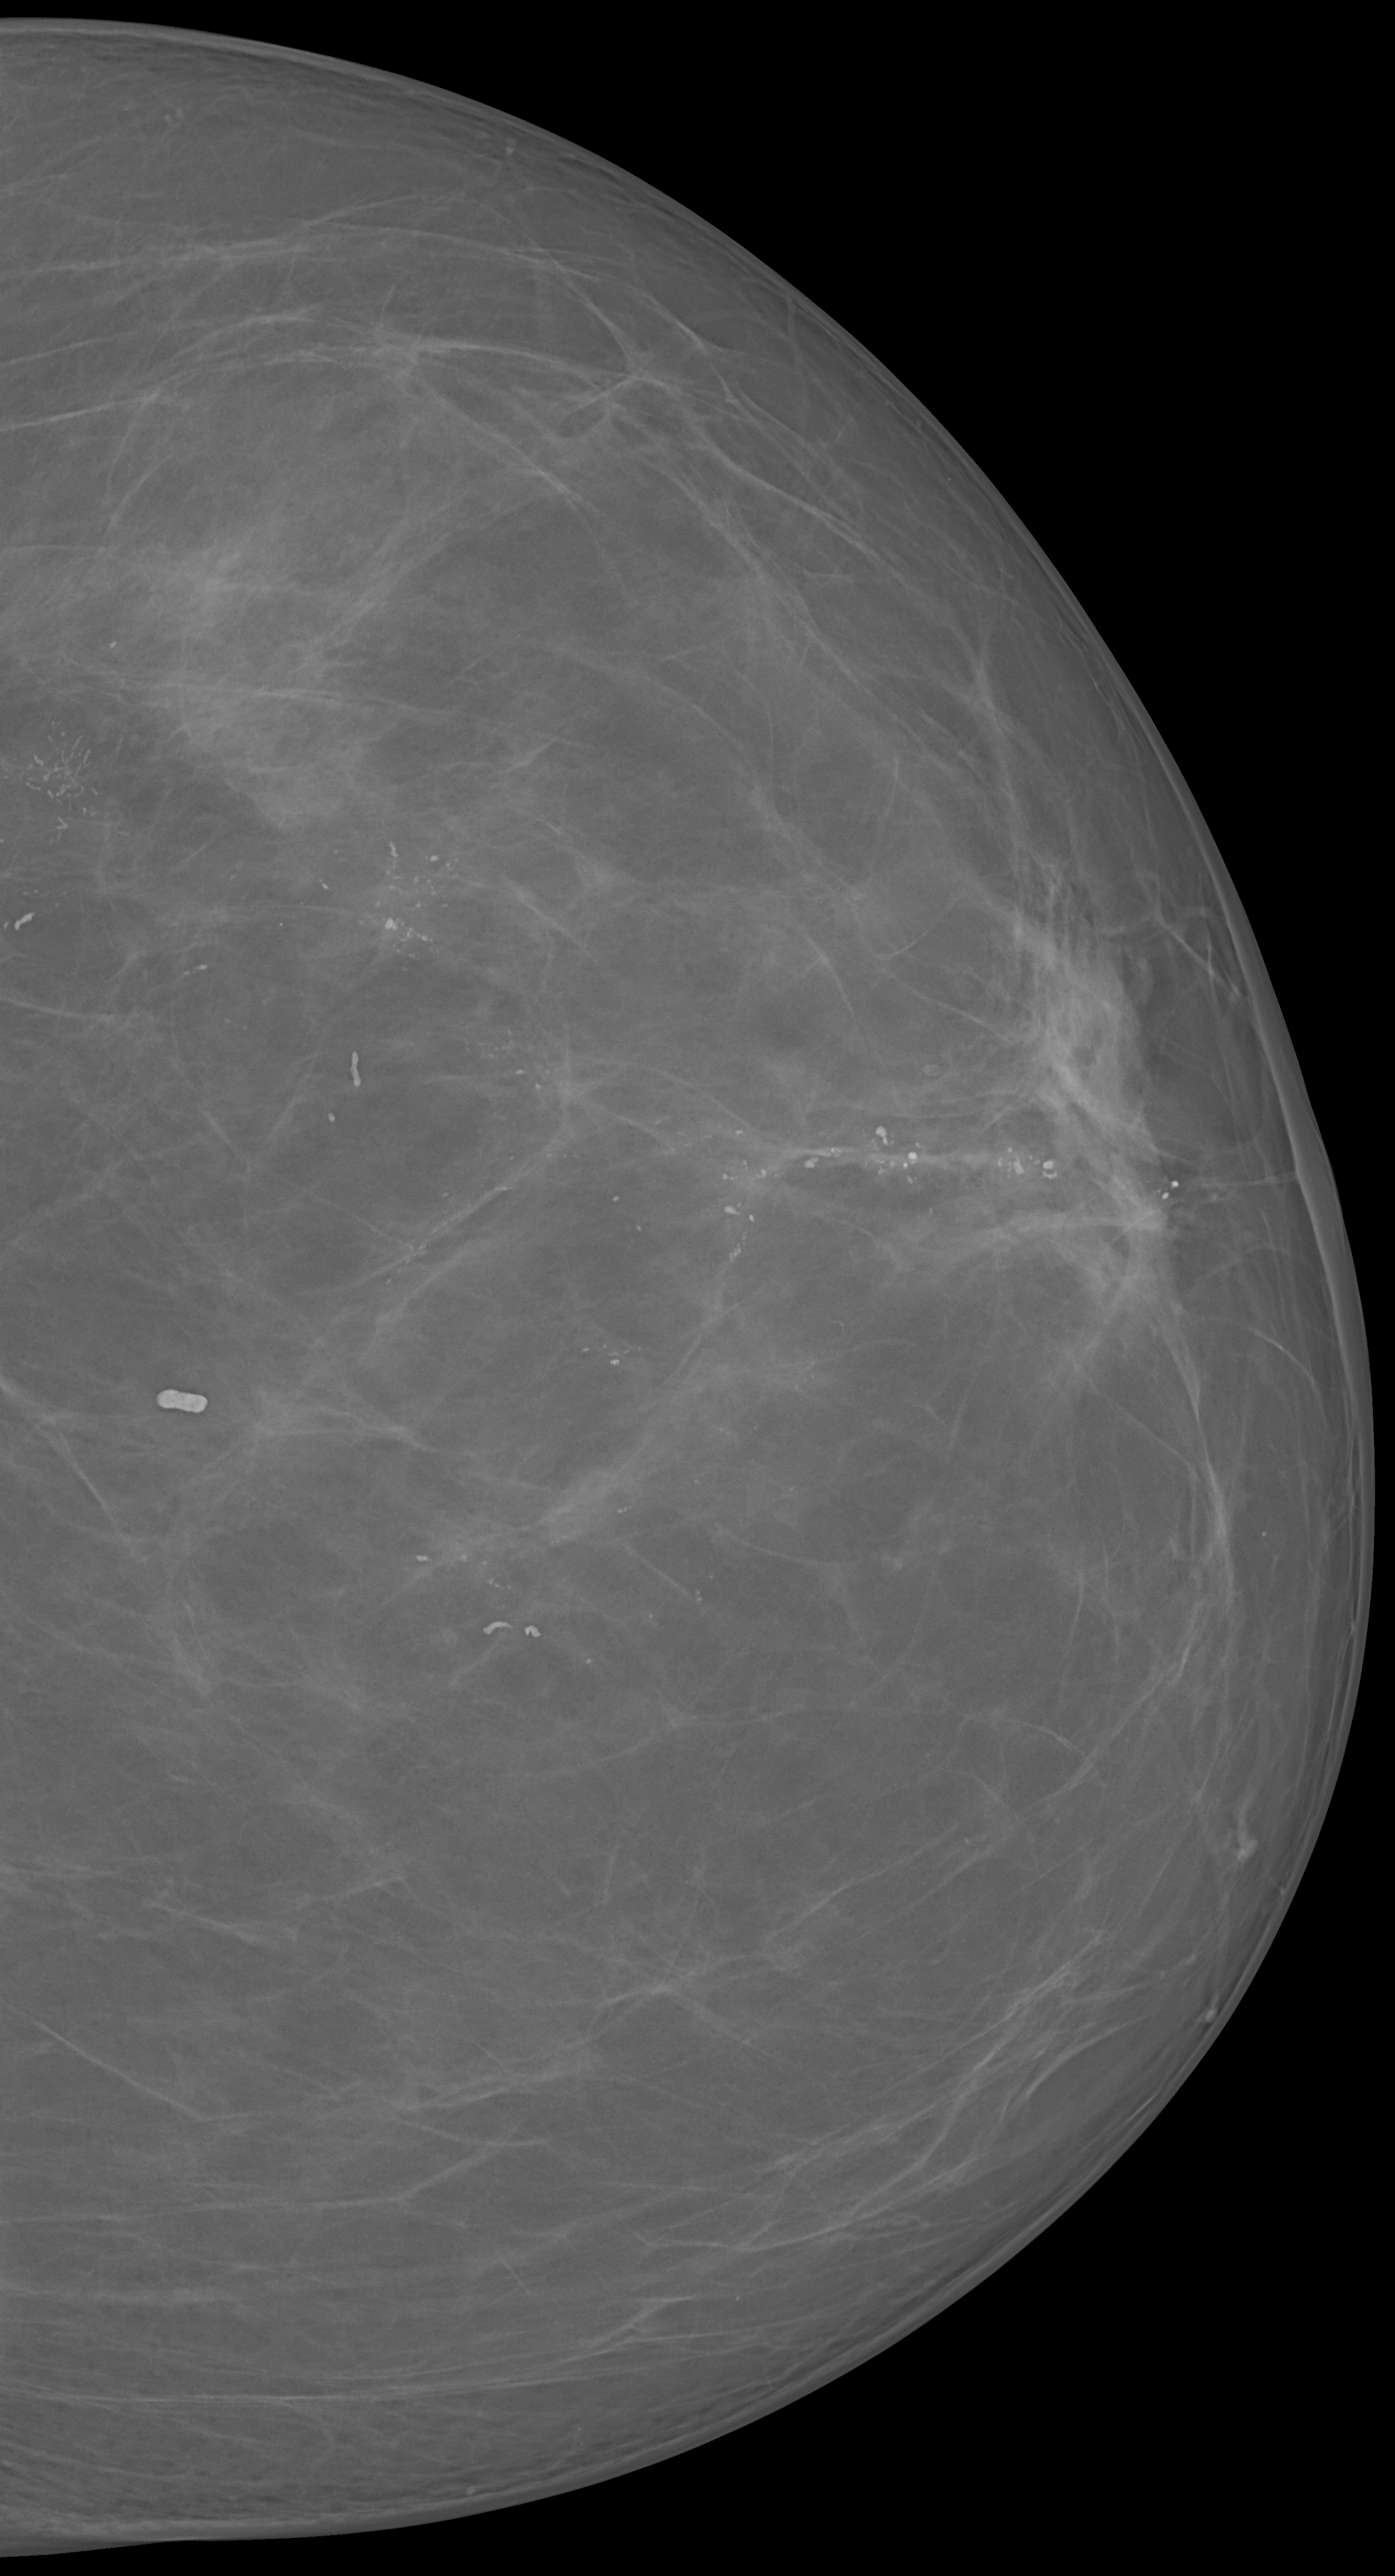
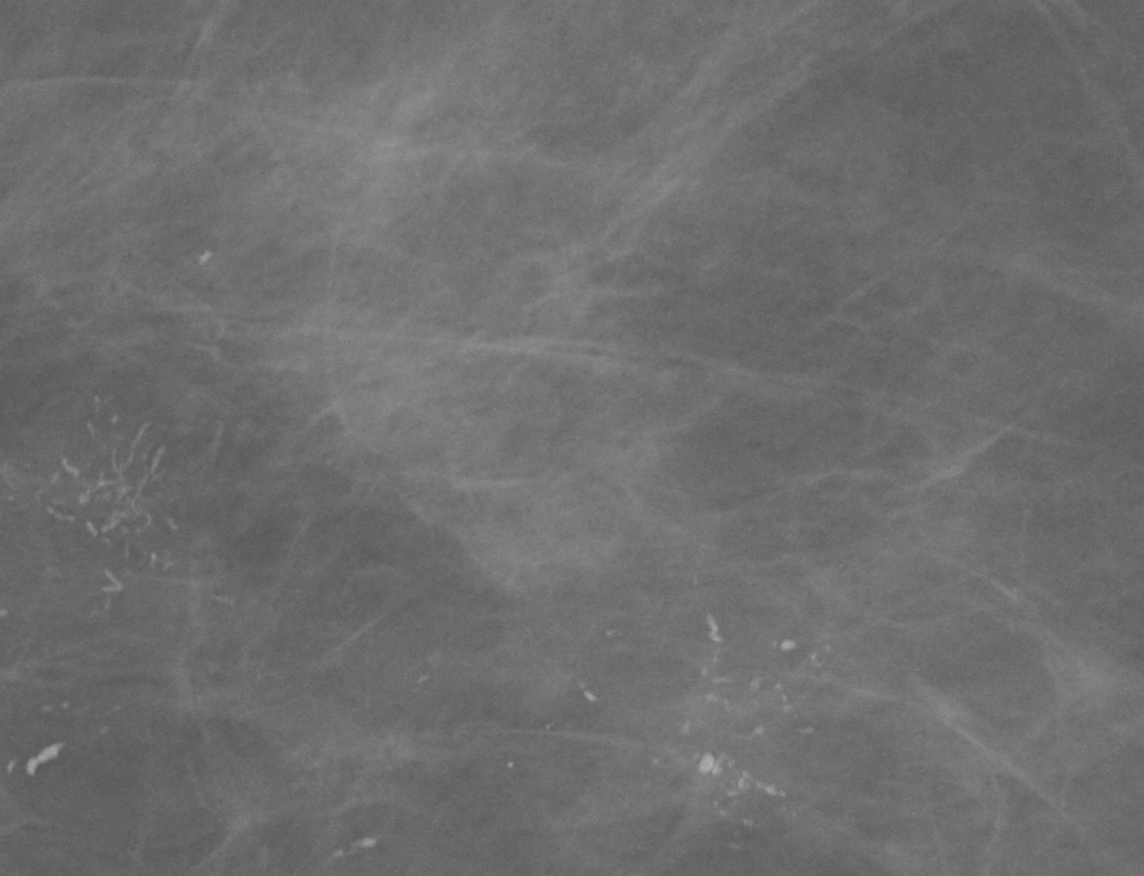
Mammogram of the left breast, craniocaudal view.
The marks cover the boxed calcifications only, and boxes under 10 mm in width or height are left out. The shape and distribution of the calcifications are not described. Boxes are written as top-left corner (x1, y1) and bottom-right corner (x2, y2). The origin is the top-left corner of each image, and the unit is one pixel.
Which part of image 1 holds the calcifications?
In image 1, three boxes mark microcalcifications, at (x1=17, y1=682, x2=157, y2=930), (x1=338, y1=844, x2=482, y2=983) and (x1=372, y1=1022, x2=1223, y2=1678).
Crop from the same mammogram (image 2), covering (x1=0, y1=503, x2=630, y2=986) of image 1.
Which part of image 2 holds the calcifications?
In image 2, the boxes around the marked calcifications lie at (x1=30, y1=325, x2=285, y2=775) and (x1=613, y1=619, x2=874, y2=872).
Image 2 contains the first and second of the boxes listed for image 1.